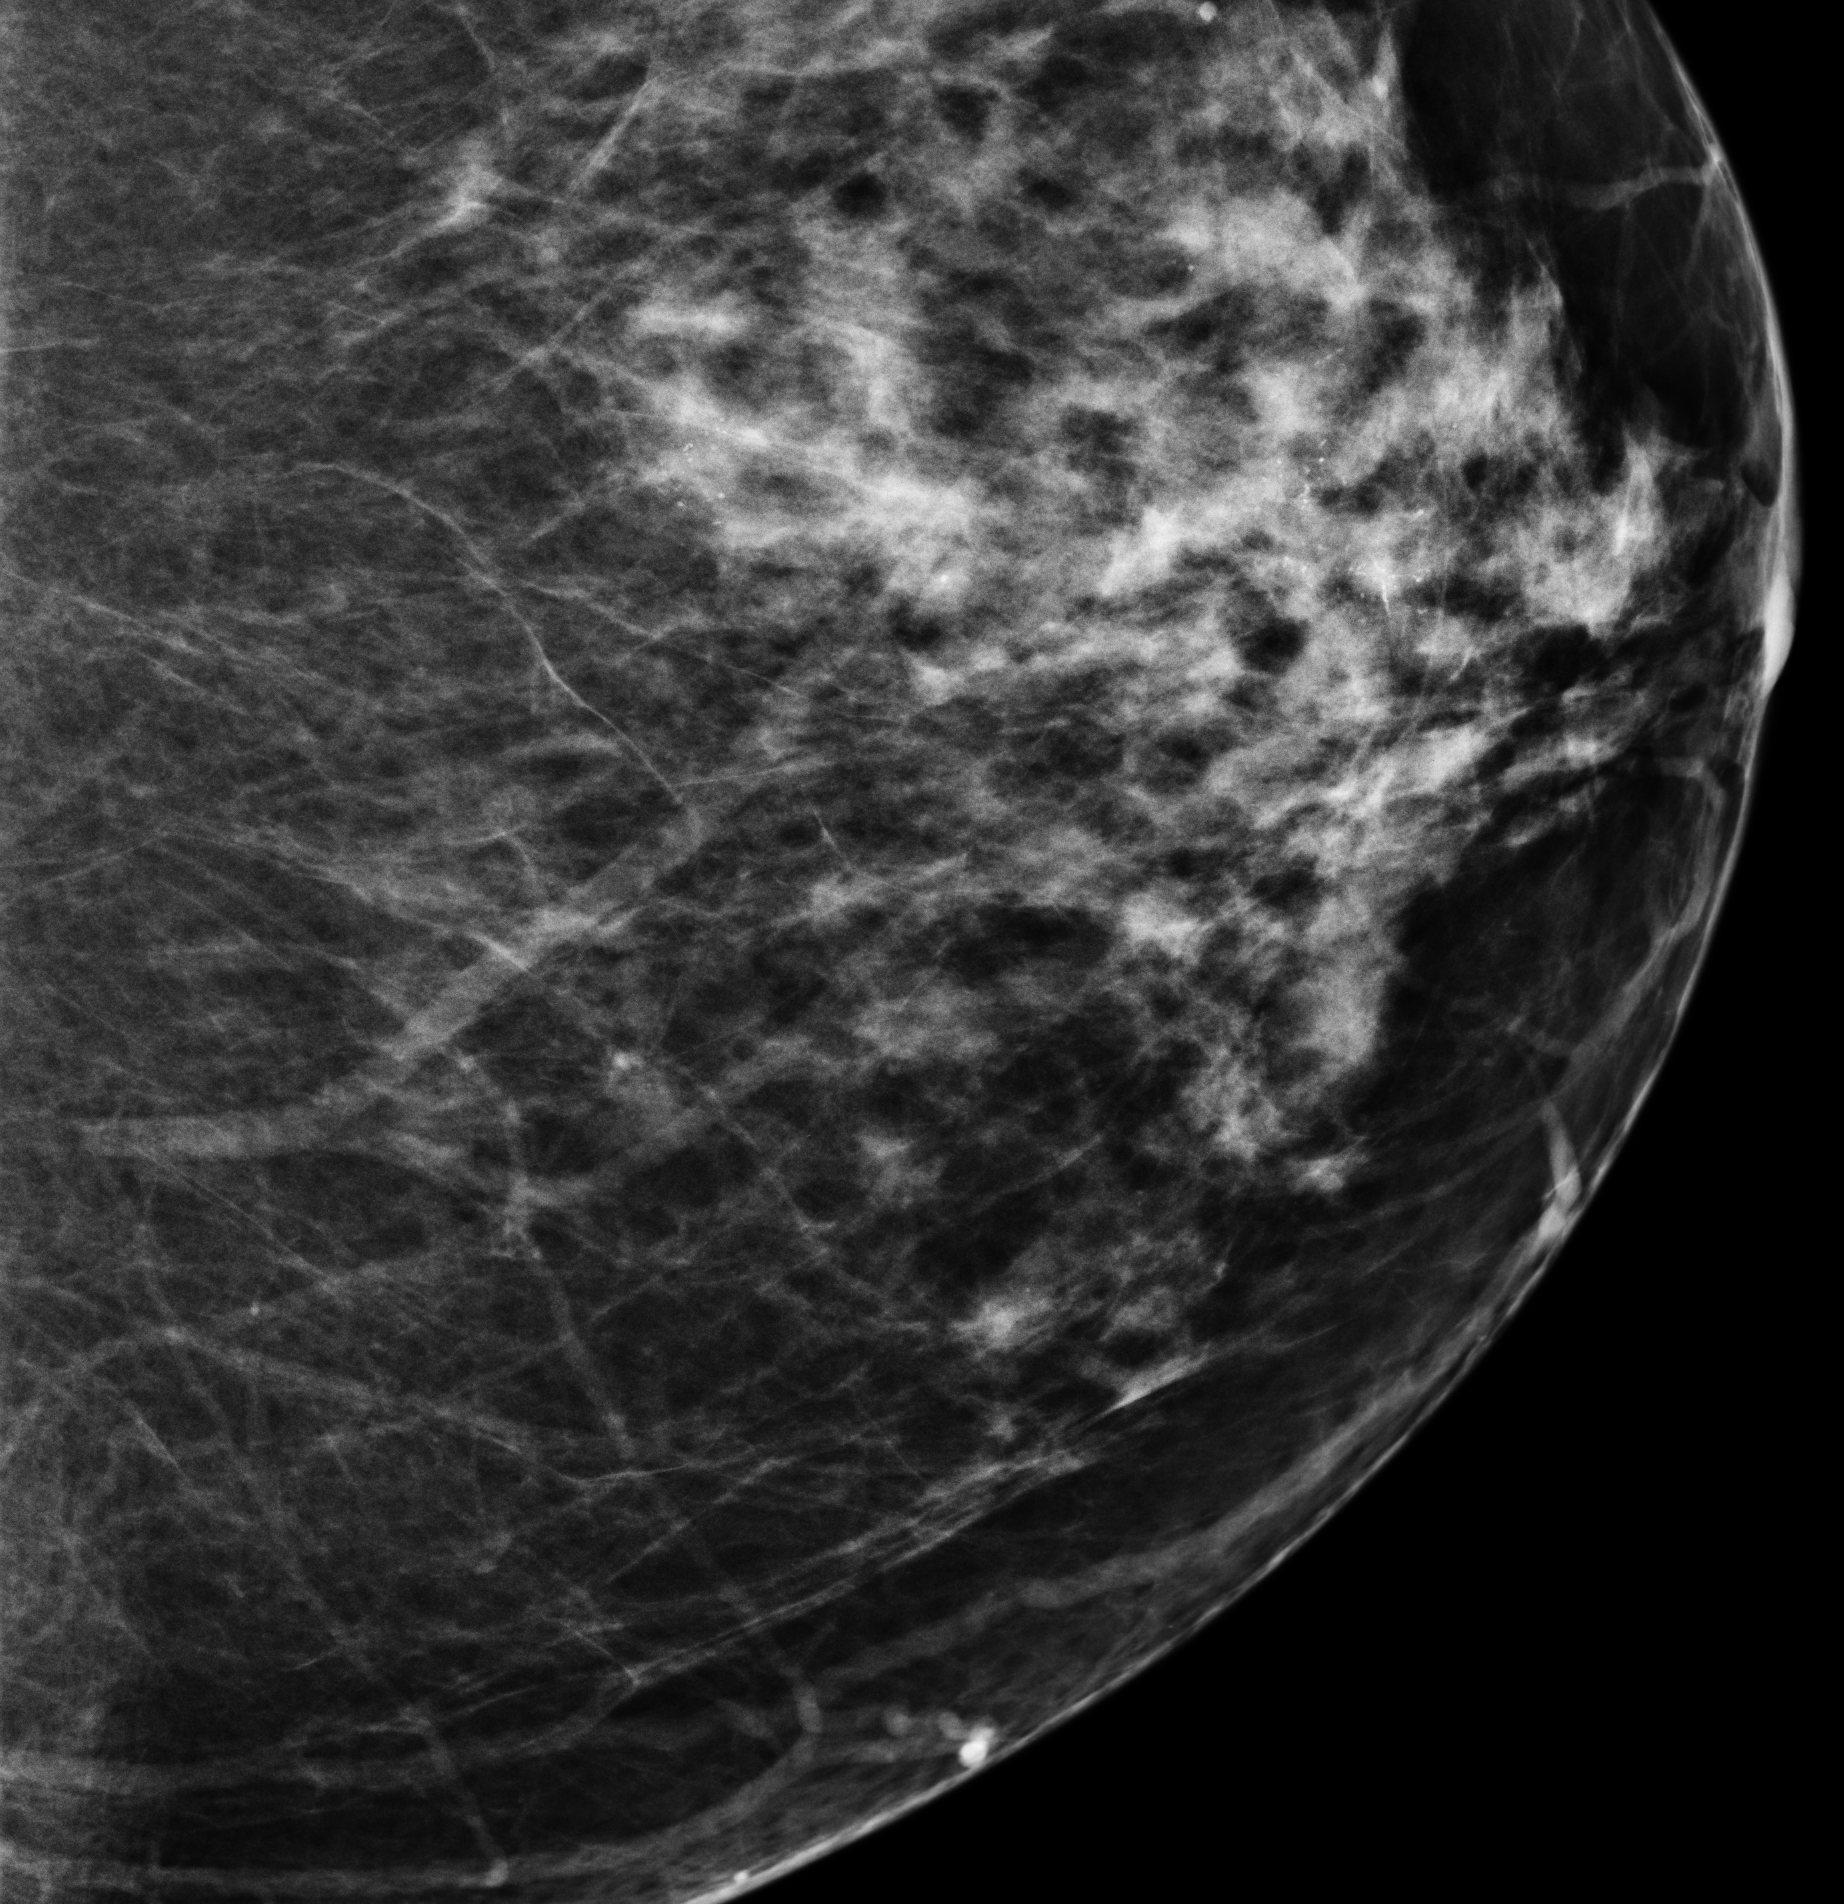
This image is cropped from a mammogram.
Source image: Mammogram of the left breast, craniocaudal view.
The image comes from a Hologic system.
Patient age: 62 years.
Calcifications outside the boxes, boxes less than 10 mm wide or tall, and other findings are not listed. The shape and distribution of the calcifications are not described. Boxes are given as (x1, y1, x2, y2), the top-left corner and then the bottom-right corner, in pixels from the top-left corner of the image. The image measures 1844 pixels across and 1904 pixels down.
The radiologists marked calcifications: (620, 321, 1621, 747).